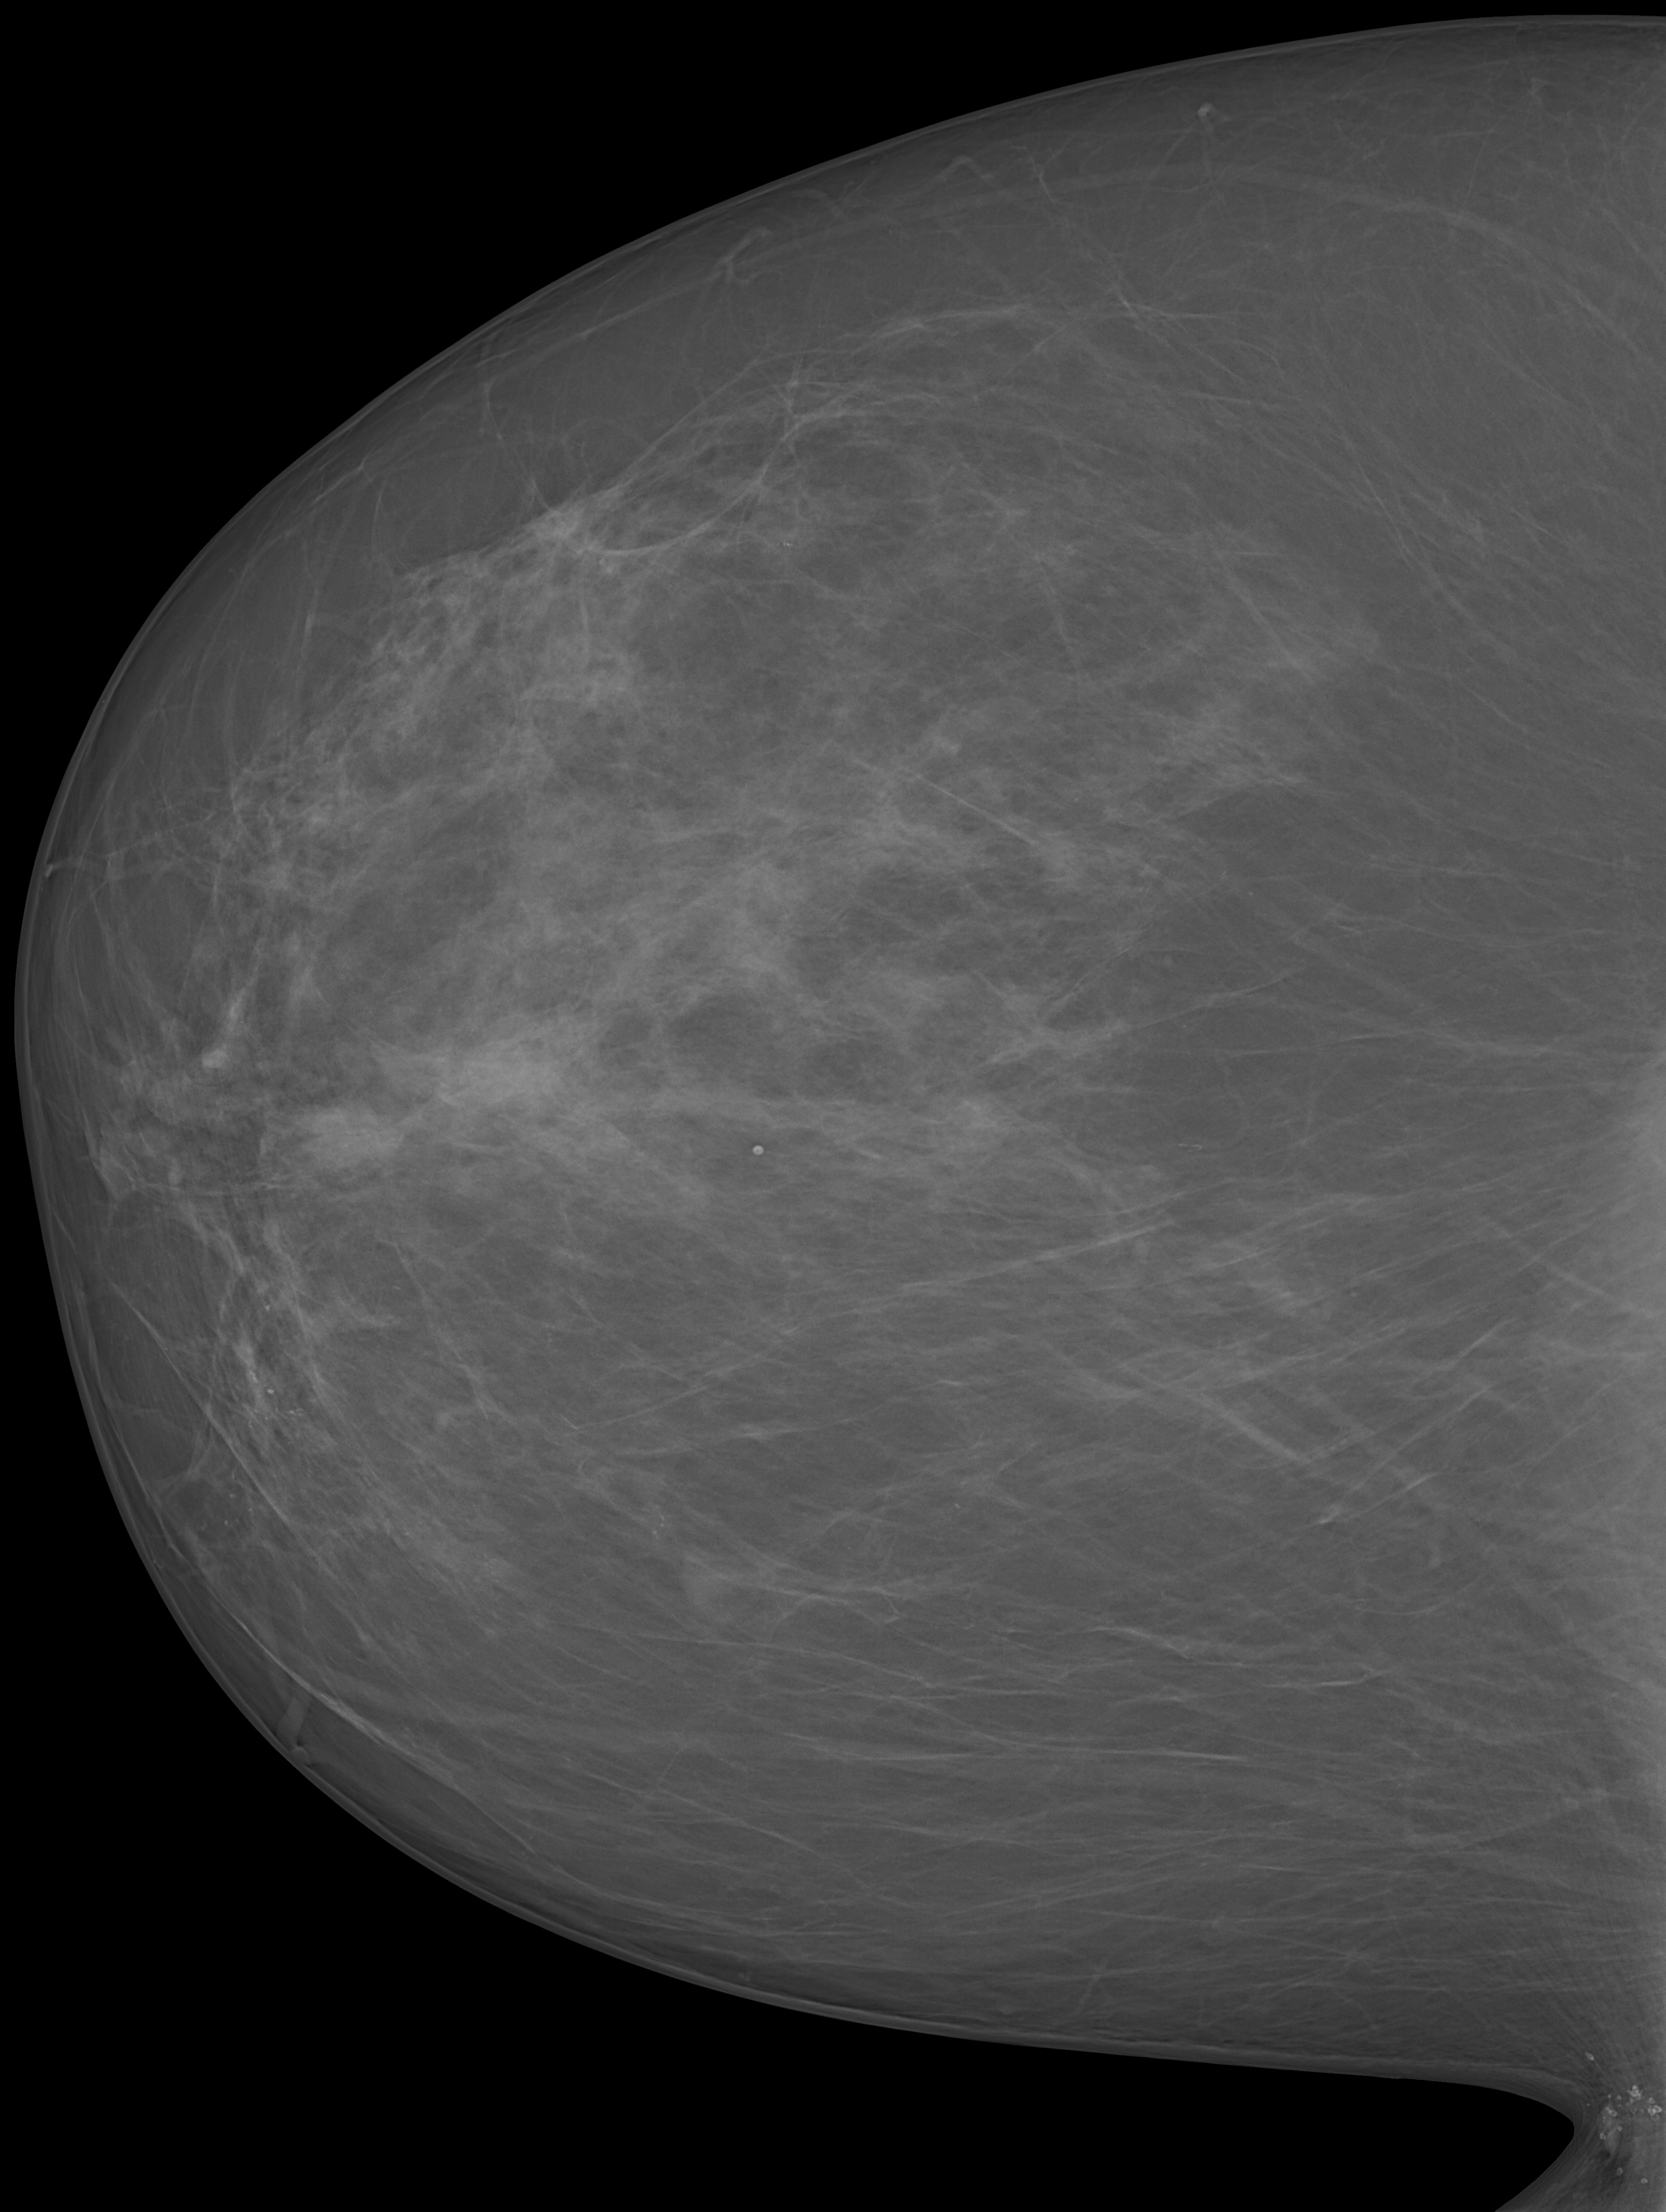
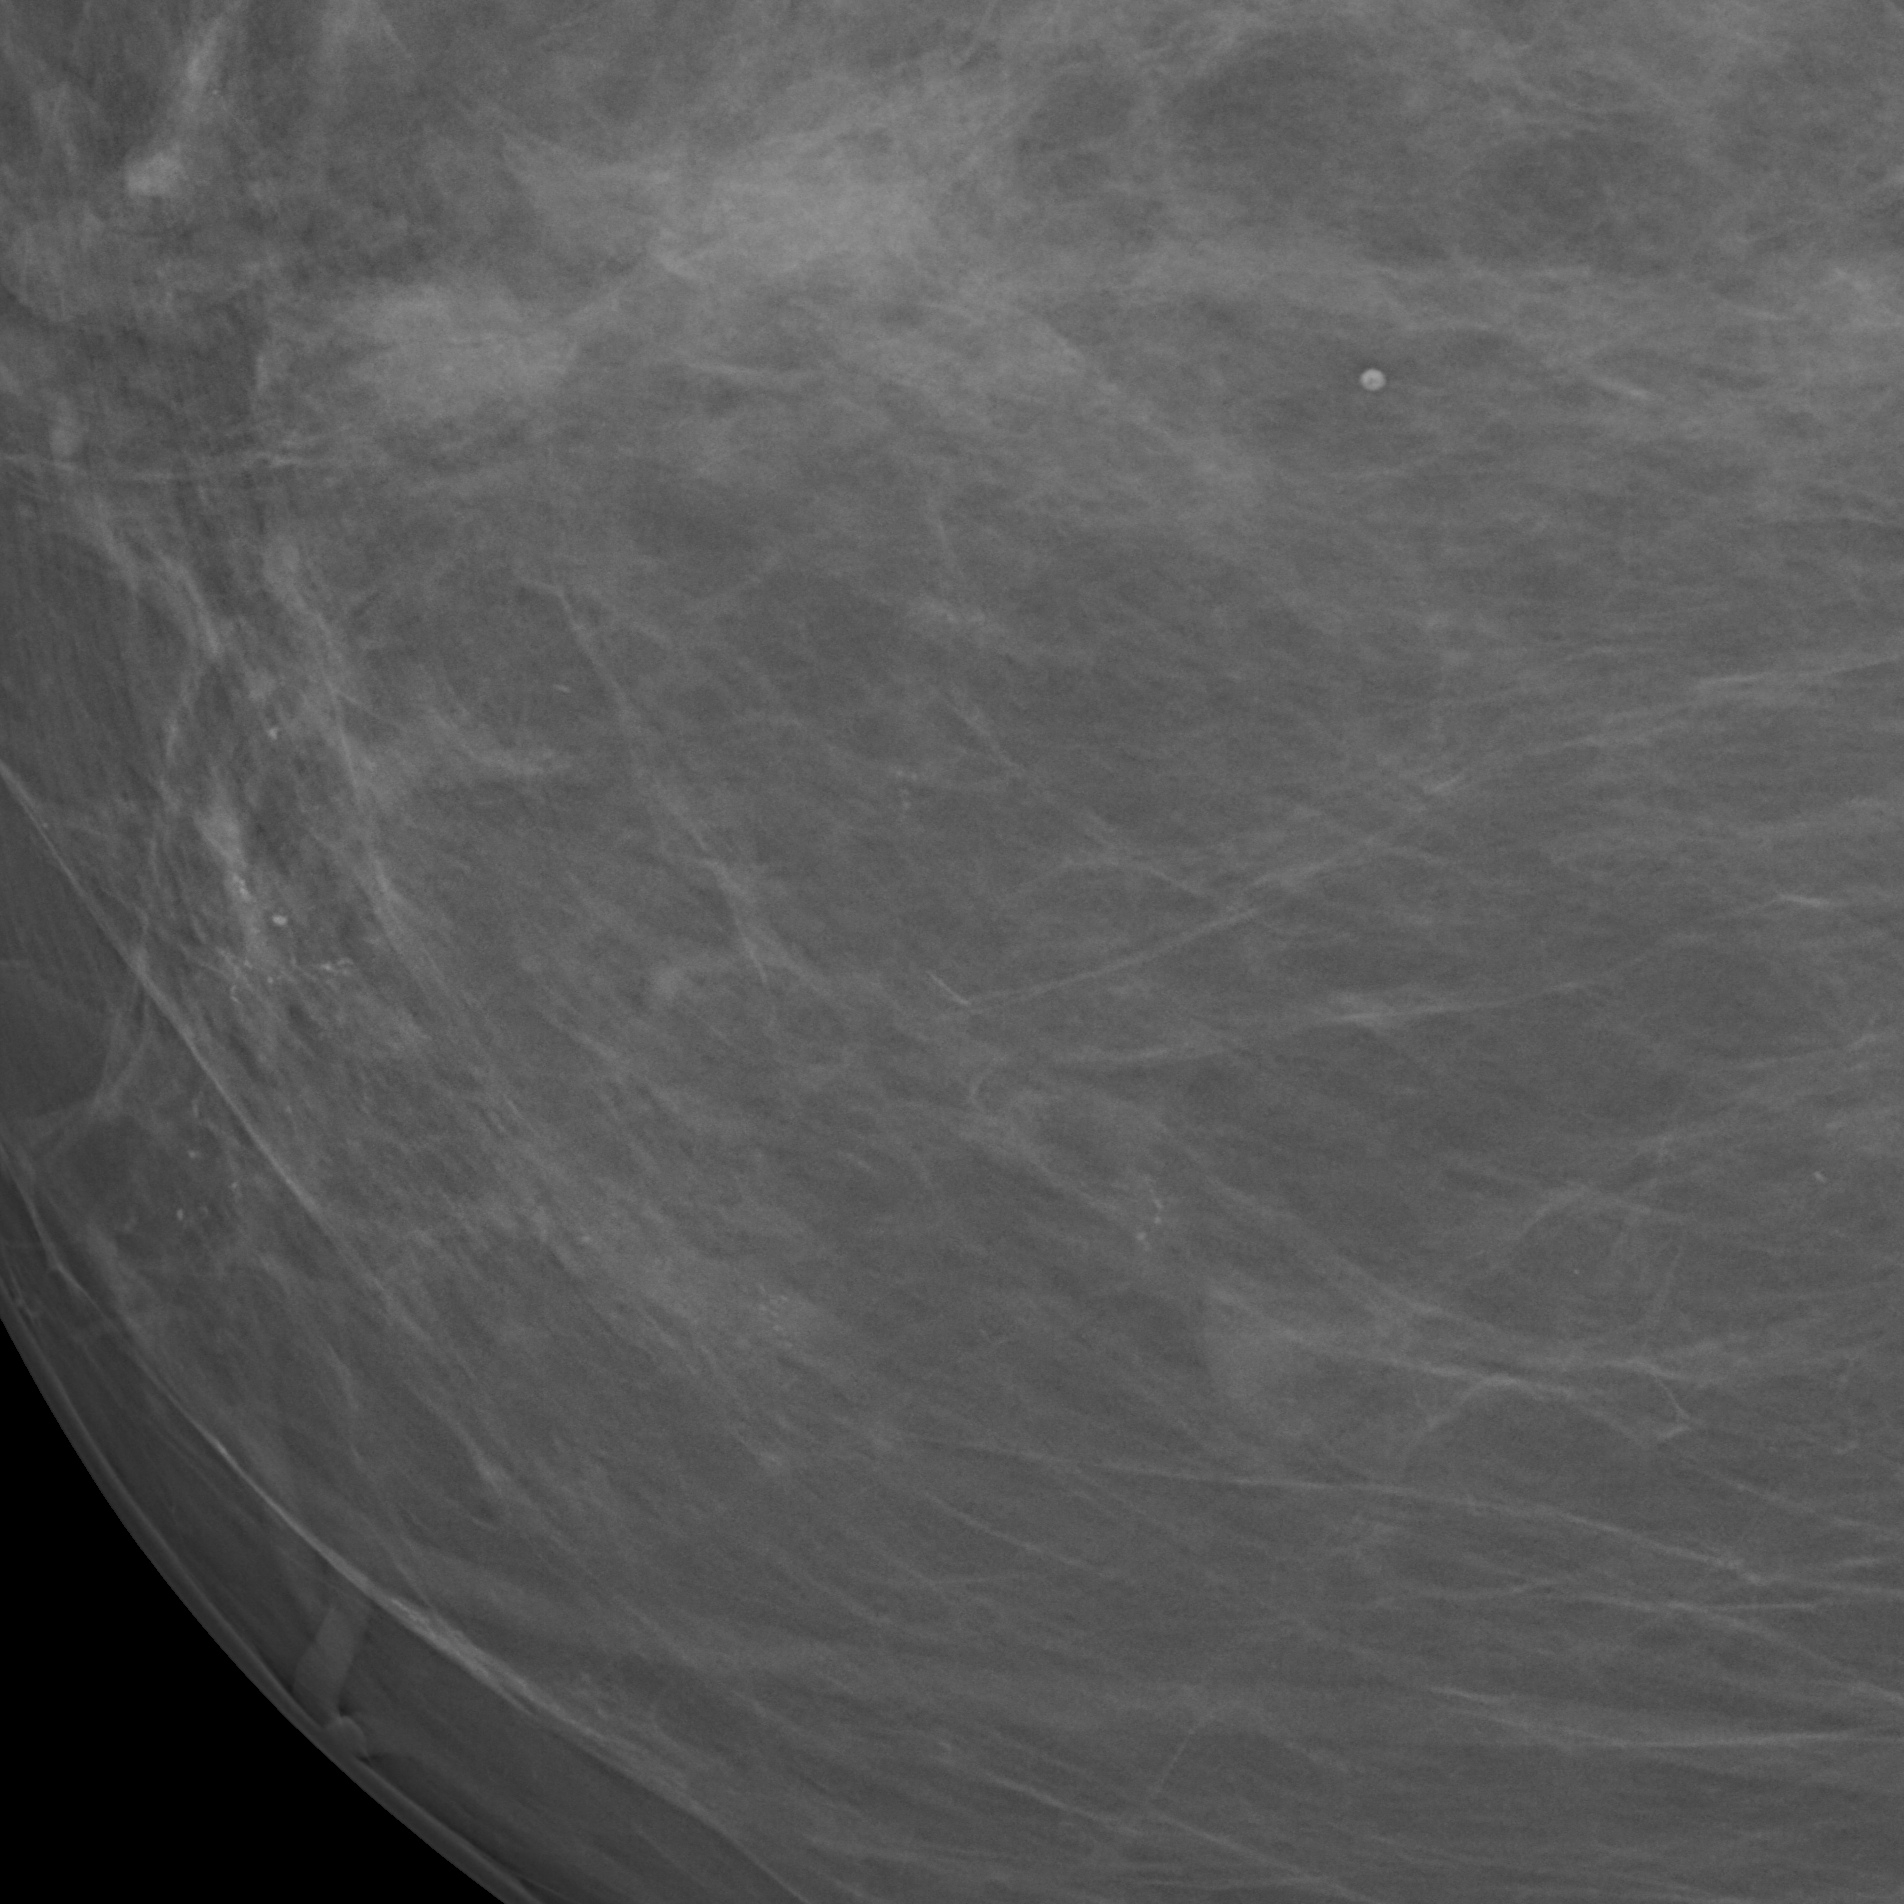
CC view, right breast, digital mammogram.
Acquired on a Philips unit.
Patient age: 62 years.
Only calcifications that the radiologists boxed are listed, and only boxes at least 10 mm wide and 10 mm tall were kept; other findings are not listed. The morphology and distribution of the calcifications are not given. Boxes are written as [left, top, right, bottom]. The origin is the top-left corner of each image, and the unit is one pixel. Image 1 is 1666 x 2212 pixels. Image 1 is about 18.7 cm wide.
Marked microcalcifications in image 1: [170, 1259, 676, 1572]
Box size (width x height): about 57 x 35 mm
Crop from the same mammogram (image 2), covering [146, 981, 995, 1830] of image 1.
Marked microcalcifications in image 2: [55, 624, 1188, 1325]